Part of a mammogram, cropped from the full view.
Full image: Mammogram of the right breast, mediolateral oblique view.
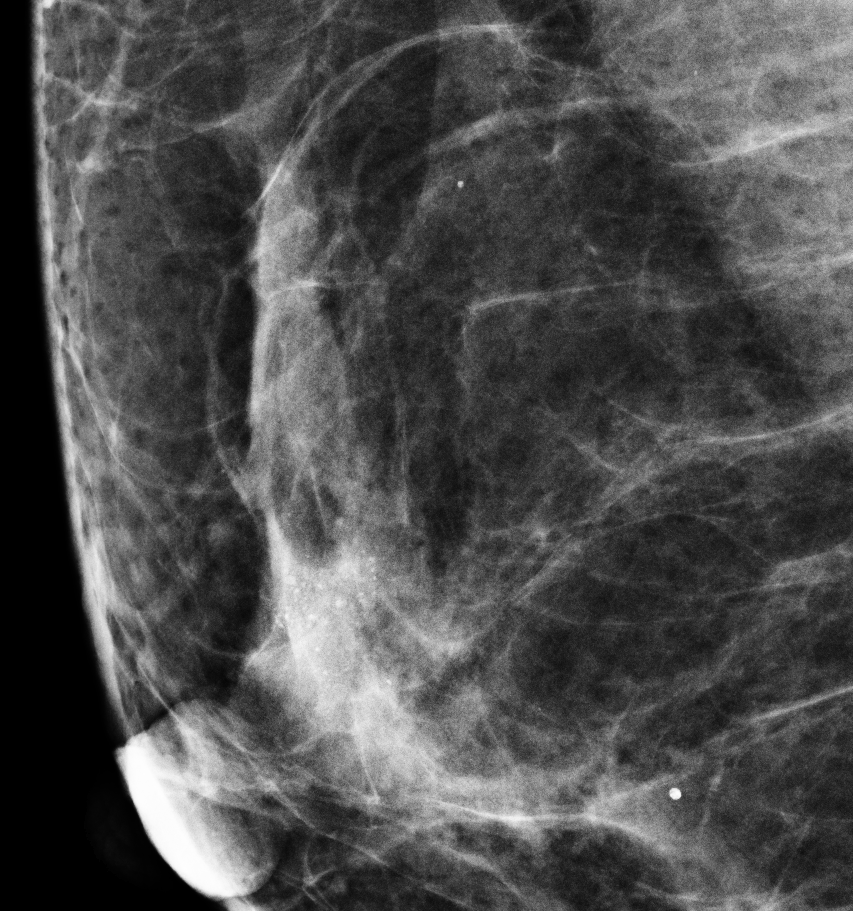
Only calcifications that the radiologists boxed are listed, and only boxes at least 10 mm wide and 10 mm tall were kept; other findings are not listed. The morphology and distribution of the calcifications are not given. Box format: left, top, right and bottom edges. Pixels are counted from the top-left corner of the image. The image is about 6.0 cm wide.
Microcalcifications are marked (one box): {"left": 272, "top": 526, "right": 452, "bottom": 689}.
The box measures about 13 x 11 mm (width x height).